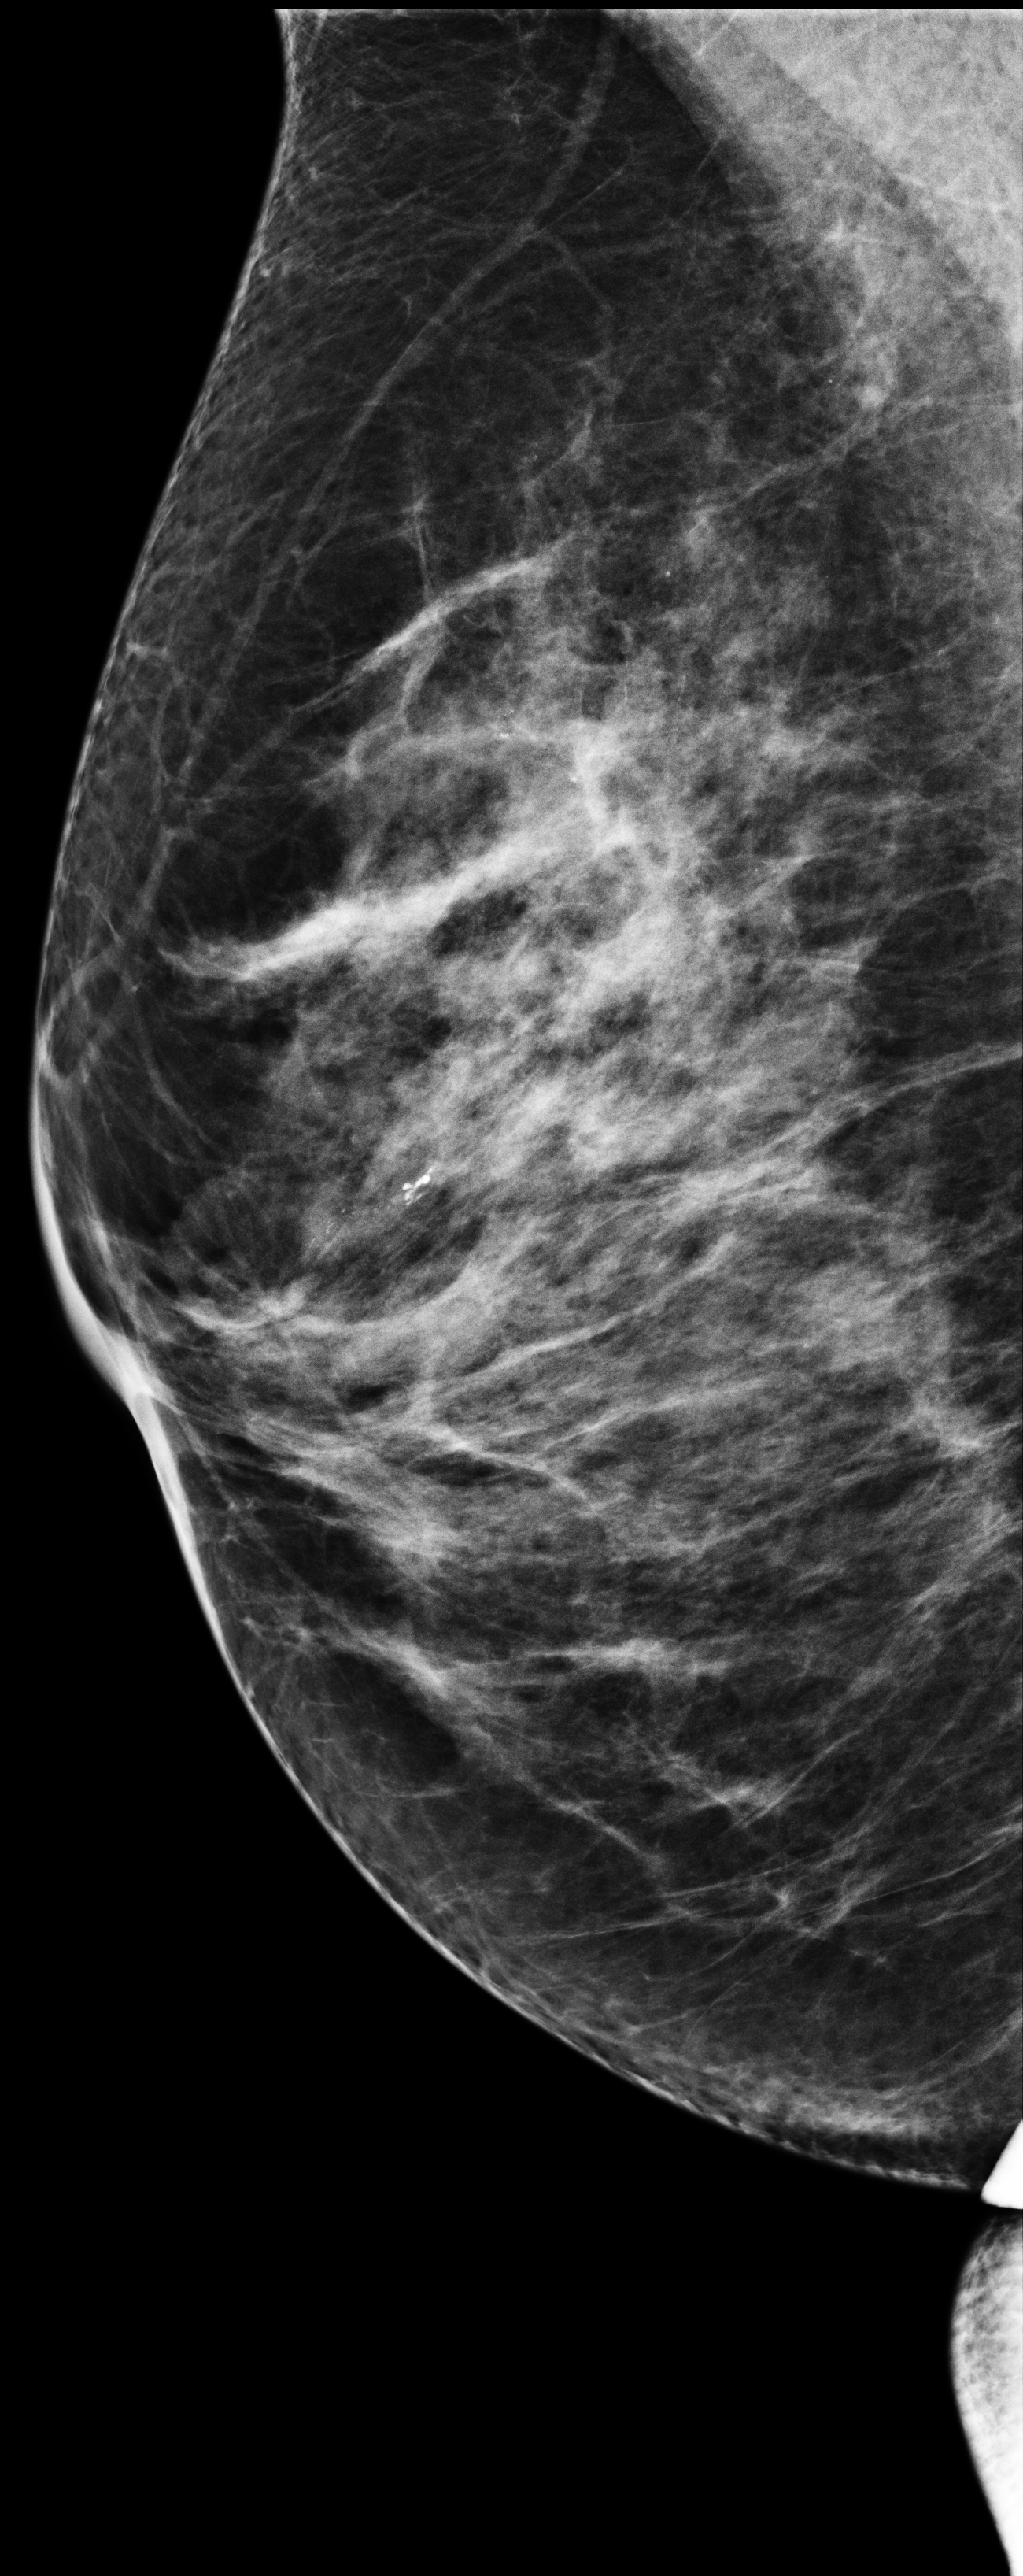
Digital mammography, right breast, mediolateral oblique projection.
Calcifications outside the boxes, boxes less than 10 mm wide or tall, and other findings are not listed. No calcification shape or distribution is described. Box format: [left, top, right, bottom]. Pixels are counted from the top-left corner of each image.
Marked microcalcifications in image 1: [291, 1162, 470, 1284]
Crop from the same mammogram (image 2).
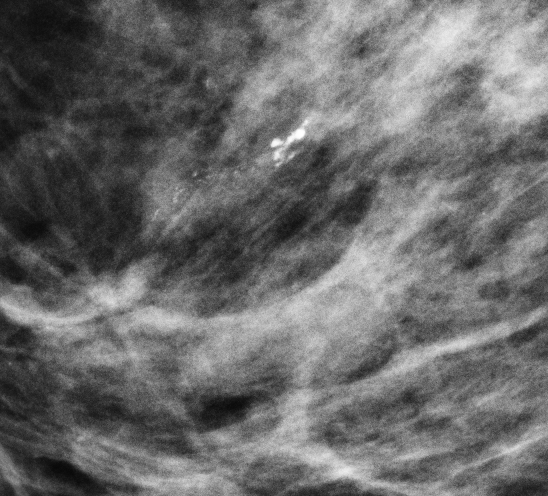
Marked microcalcifications in image 2: [129, 112, 356, 267]